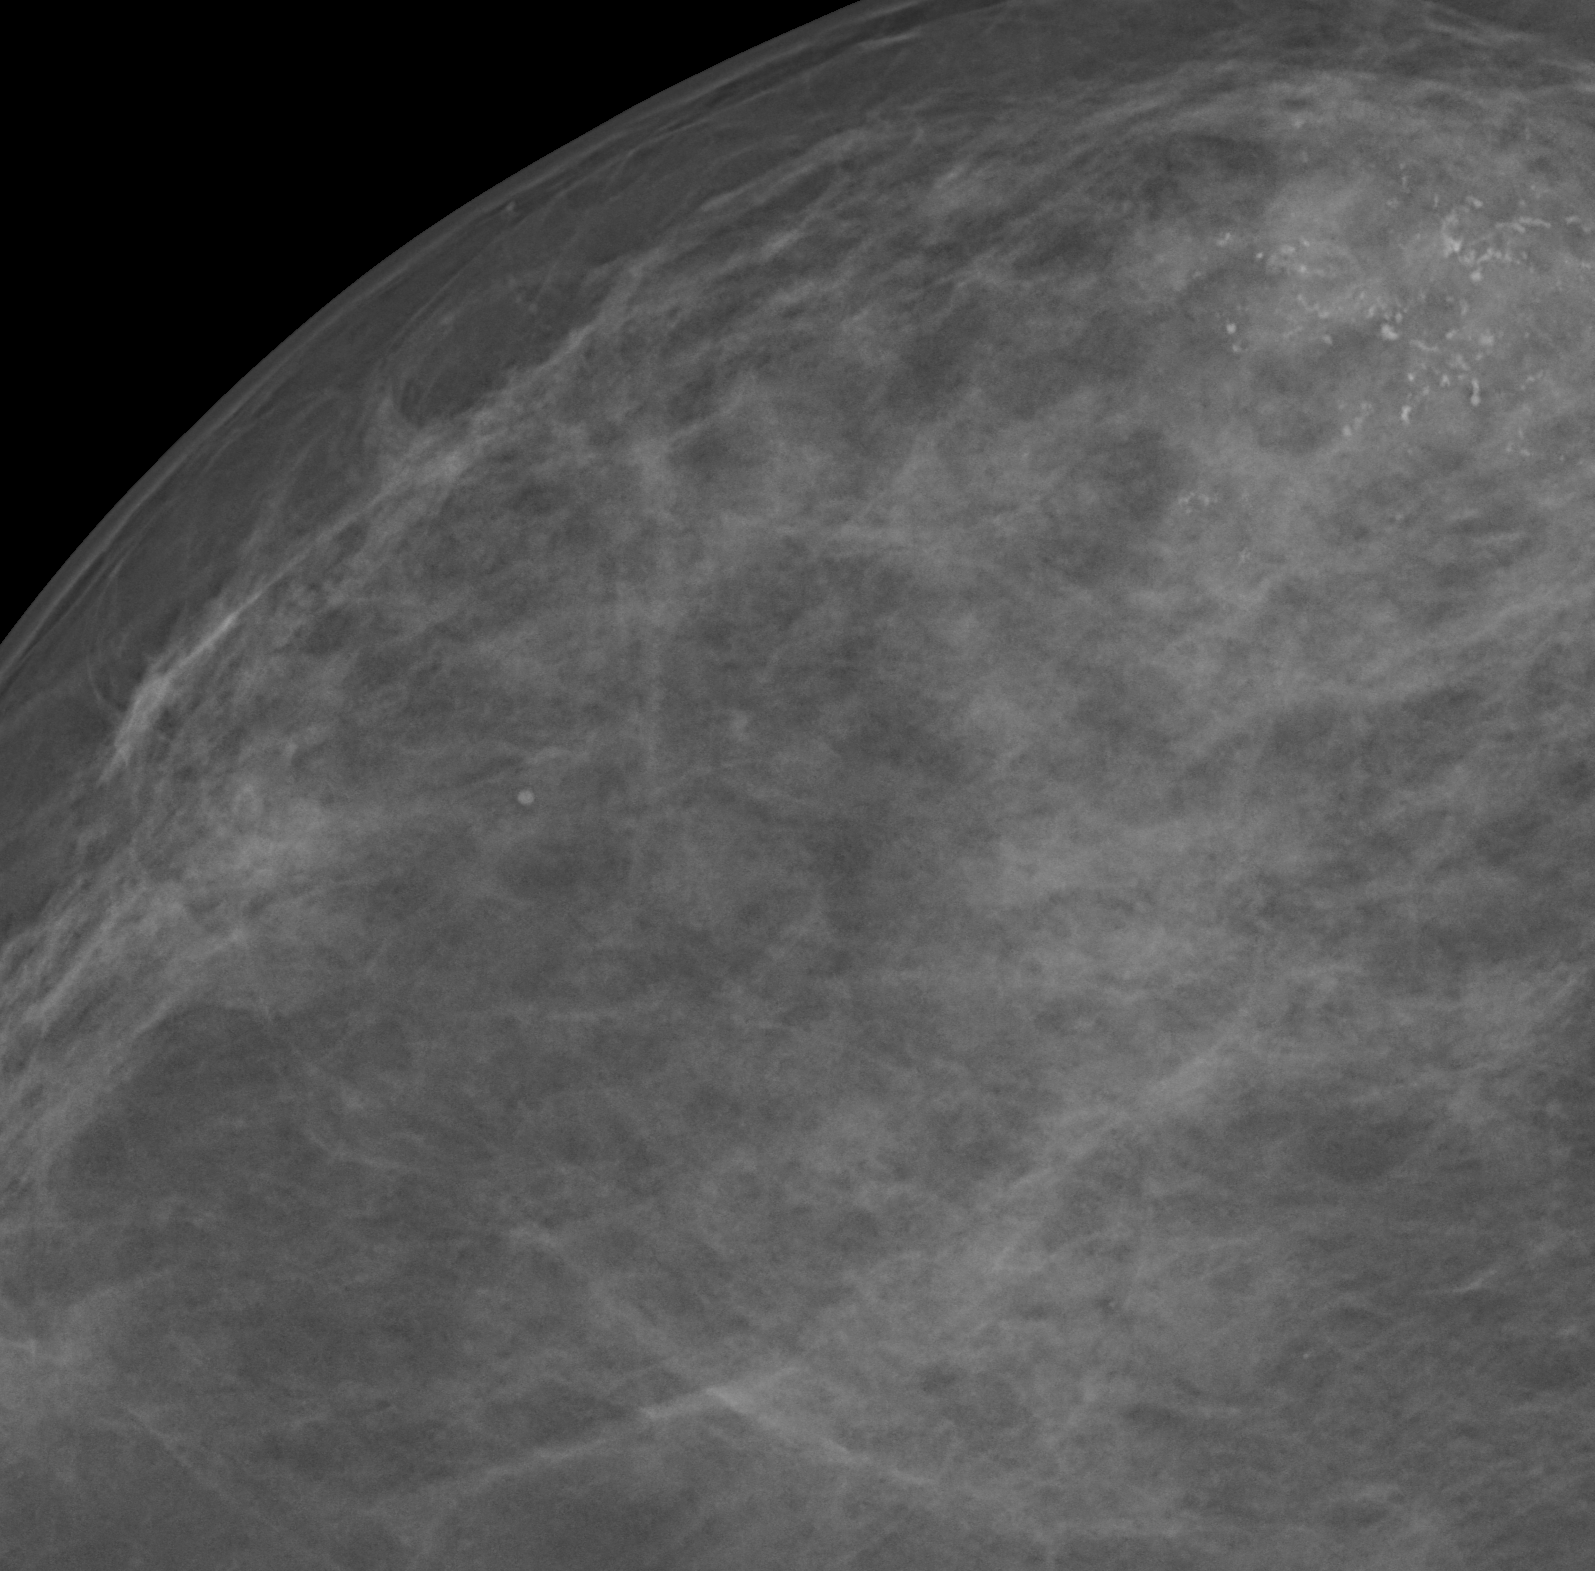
This image is cropped from a mammogram.
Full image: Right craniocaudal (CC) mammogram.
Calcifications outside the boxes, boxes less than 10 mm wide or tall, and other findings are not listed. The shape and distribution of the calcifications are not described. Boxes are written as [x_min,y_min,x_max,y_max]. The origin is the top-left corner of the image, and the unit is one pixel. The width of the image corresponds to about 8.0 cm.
{"finding": "calcifications", "boxes": [[1163,86,1595,530]], "box_sizes": ["22 x 22 mm"]}